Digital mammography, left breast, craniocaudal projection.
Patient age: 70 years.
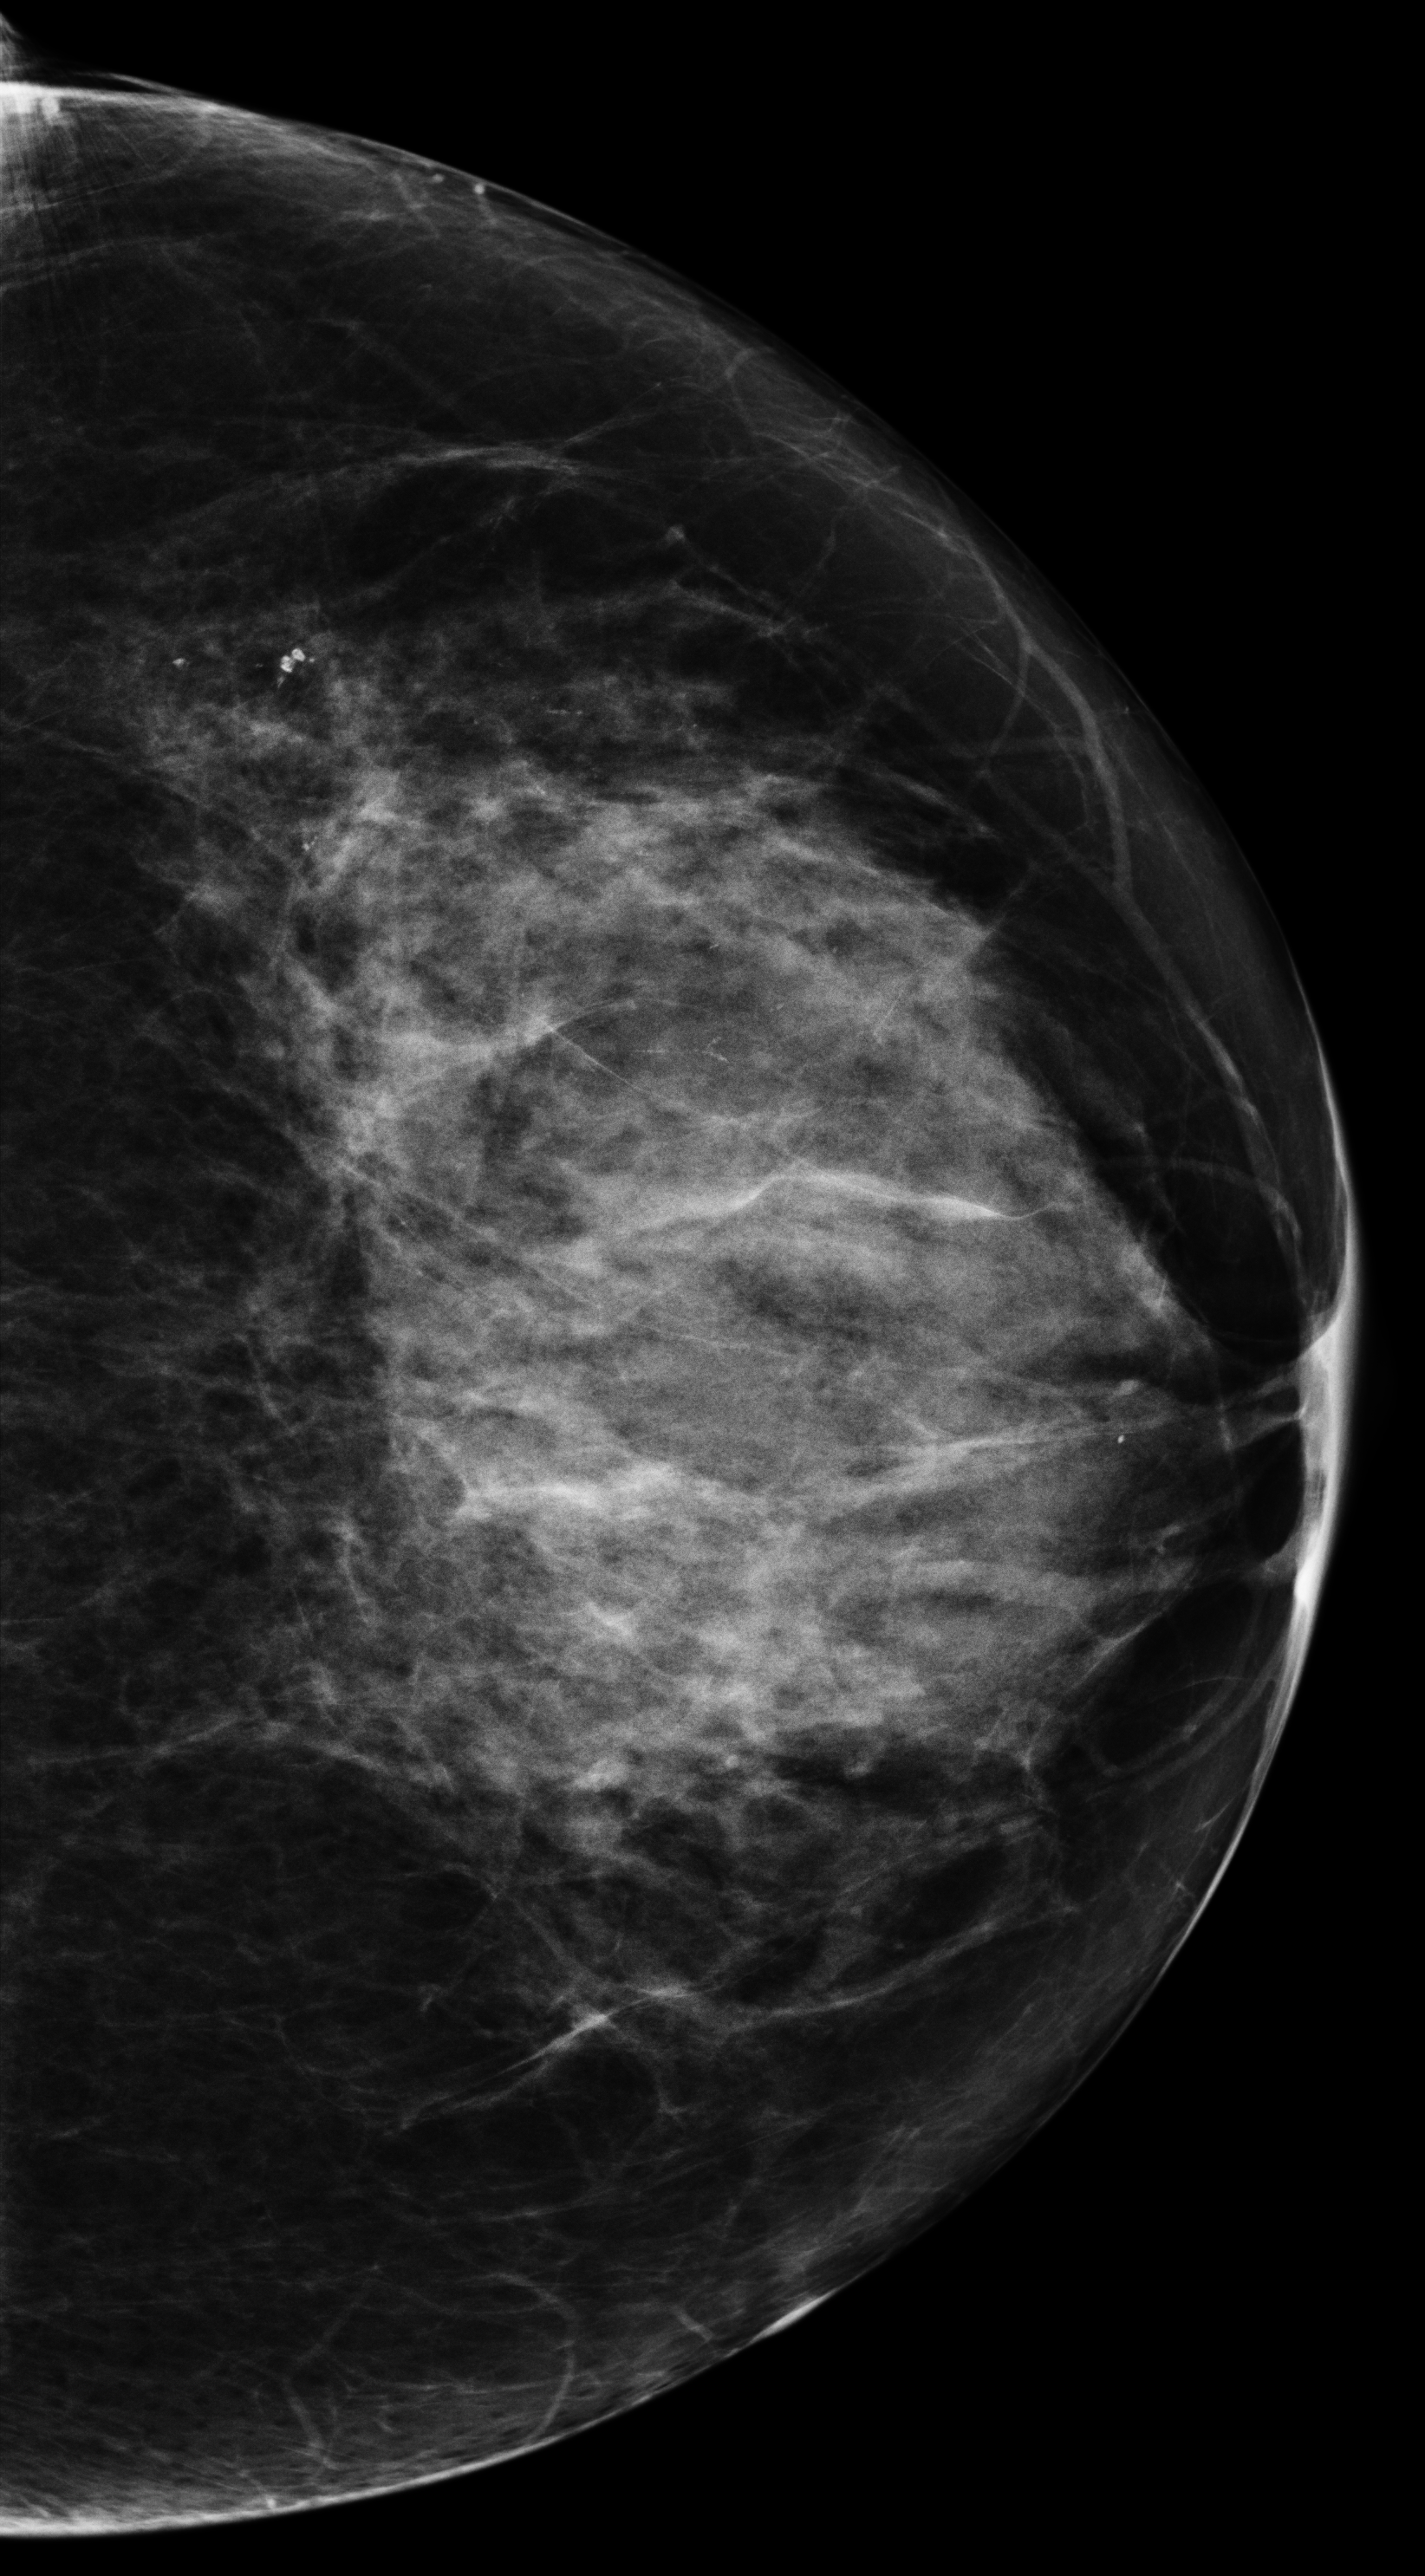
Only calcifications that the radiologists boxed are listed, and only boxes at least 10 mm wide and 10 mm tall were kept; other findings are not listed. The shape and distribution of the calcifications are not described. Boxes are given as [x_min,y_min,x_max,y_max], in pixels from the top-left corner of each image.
The radiologists marked microcalcifications in image 1: [442,661,875,1070].
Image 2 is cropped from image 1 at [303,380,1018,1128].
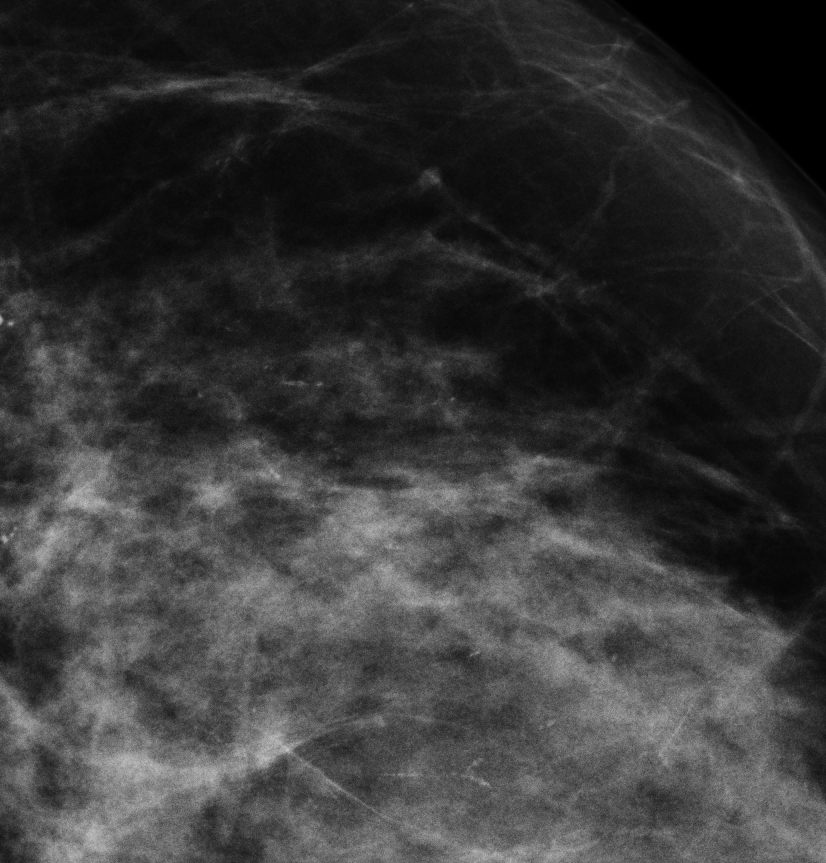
The radiologists marked microcalcifications in image 2: [161,325,660,796].